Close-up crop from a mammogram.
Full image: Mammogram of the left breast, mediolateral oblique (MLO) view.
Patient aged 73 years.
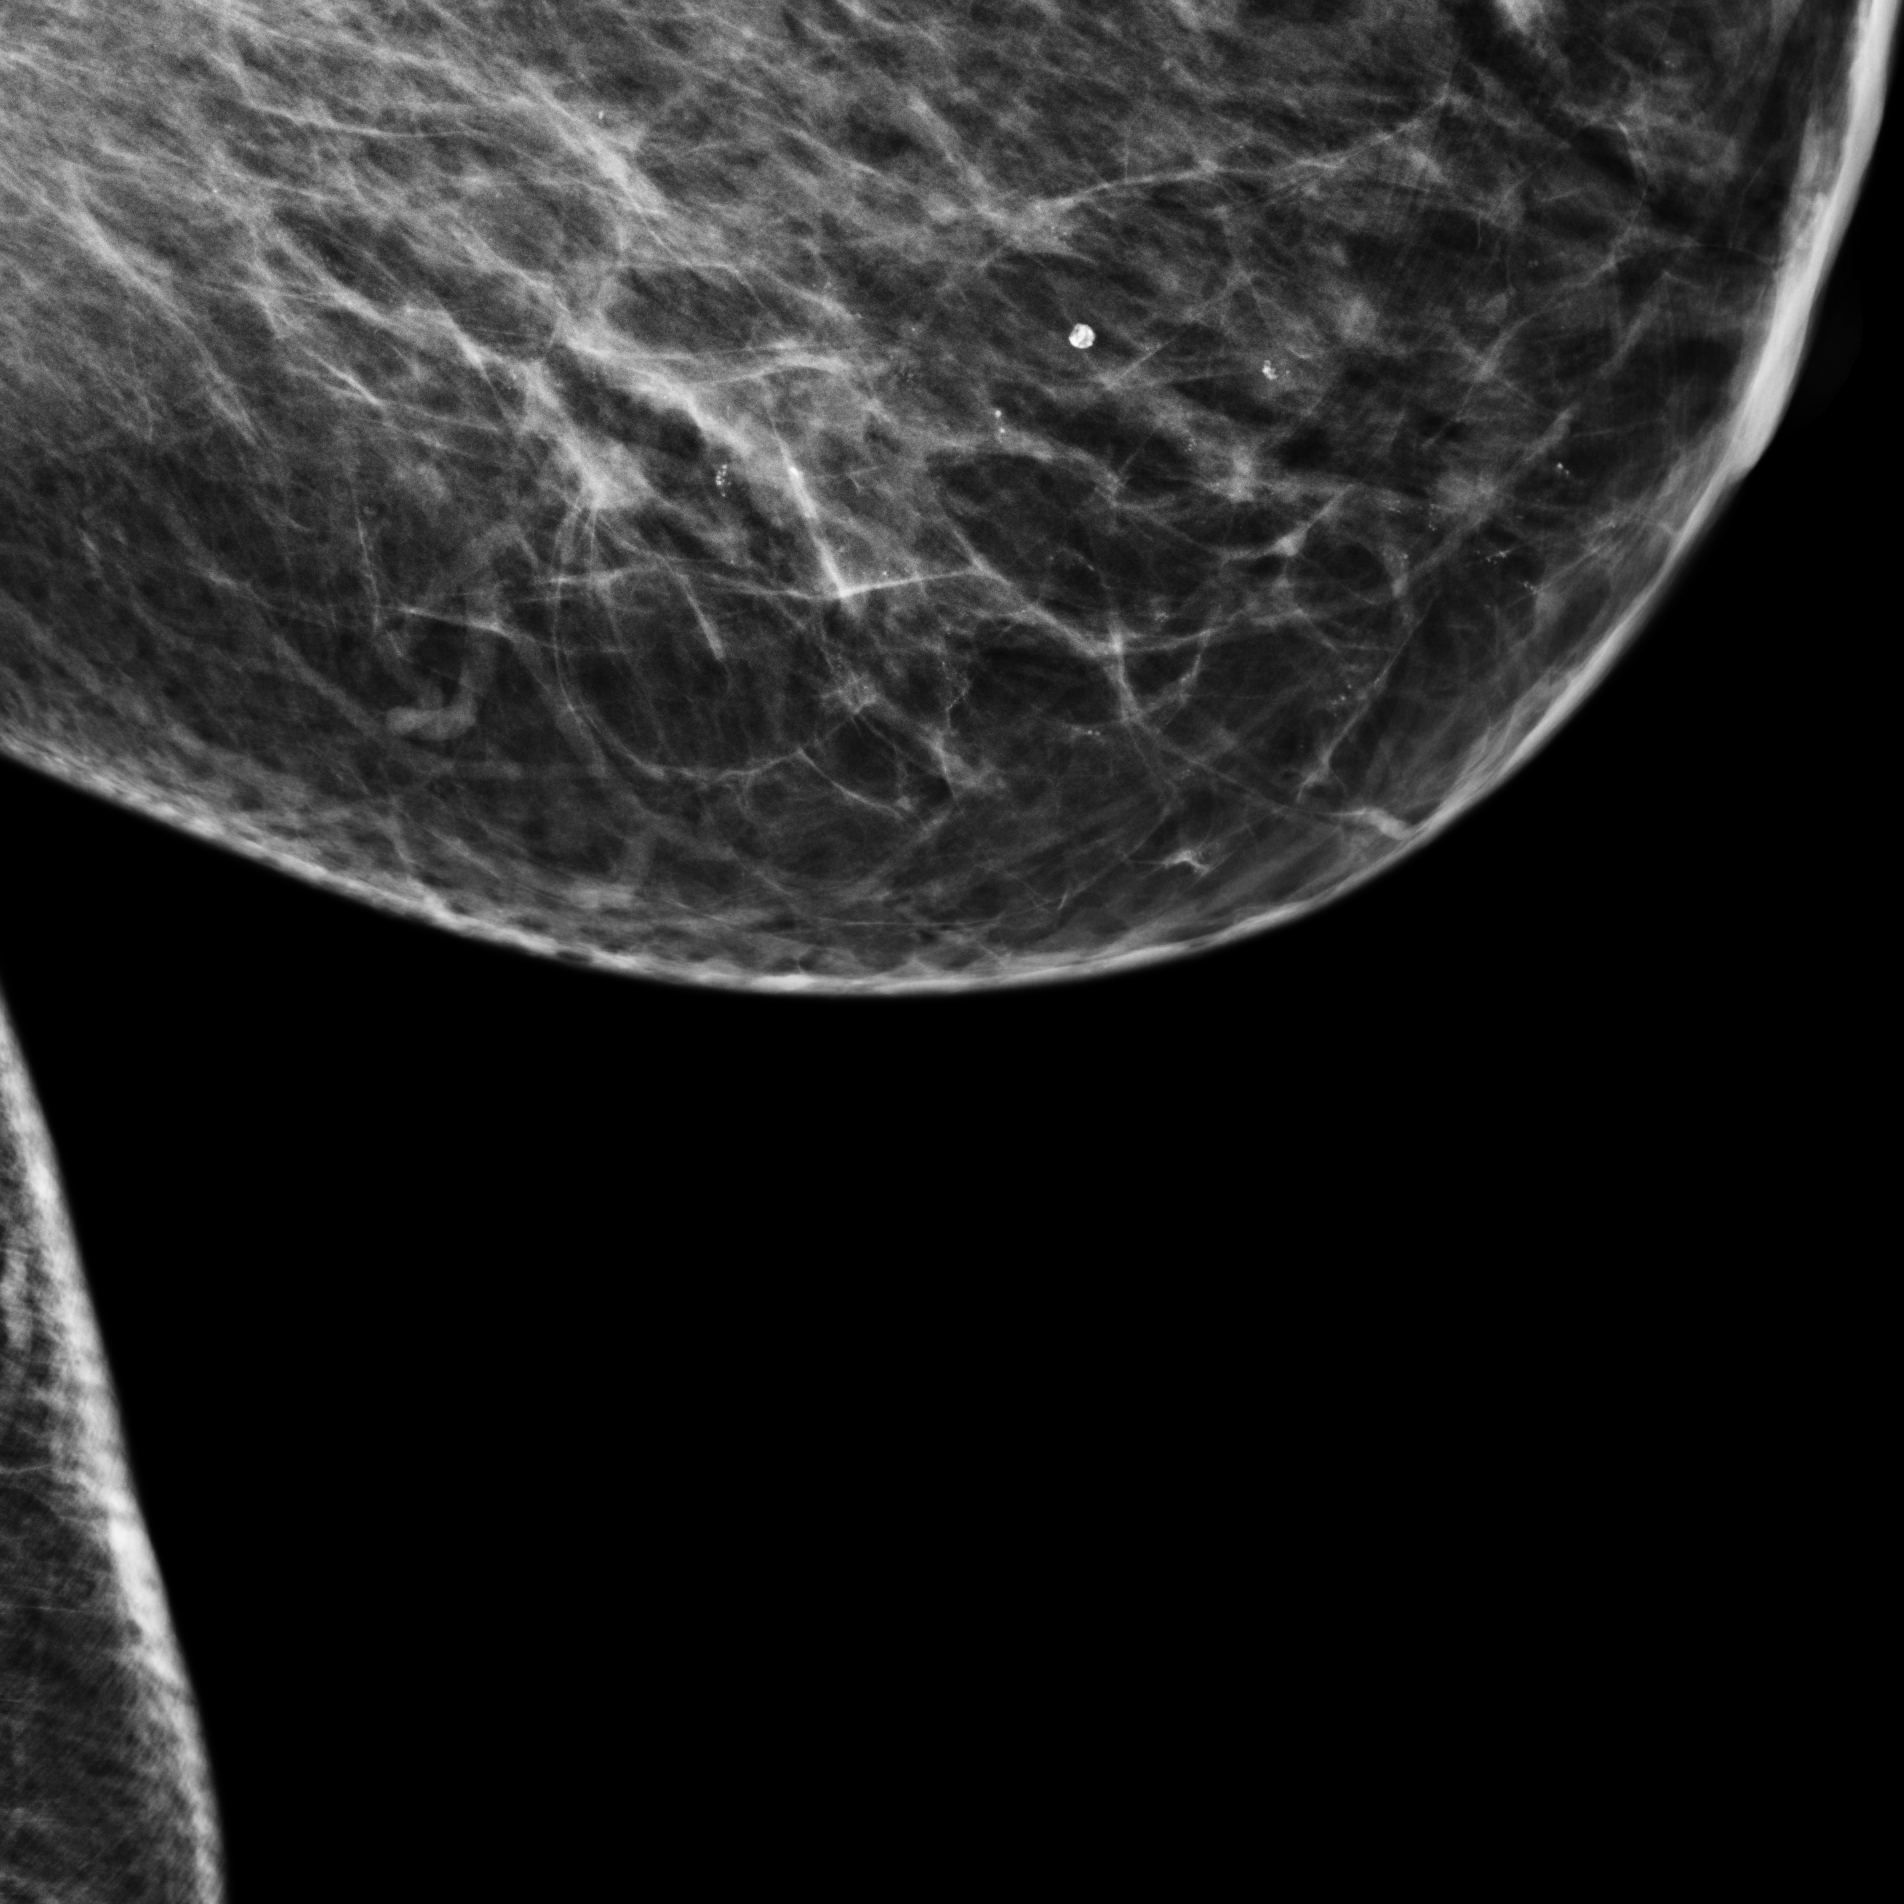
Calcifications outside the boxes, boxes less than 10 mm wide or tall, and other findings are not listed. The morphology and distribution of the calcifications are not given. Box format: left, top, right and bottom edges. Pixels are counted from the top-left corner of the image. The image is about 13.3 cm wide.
The radiologists marked microcalcifications: (left=439, top=203, right=1761, bottom=723).
Size of the box: about 93 x 36 mm (width x height).